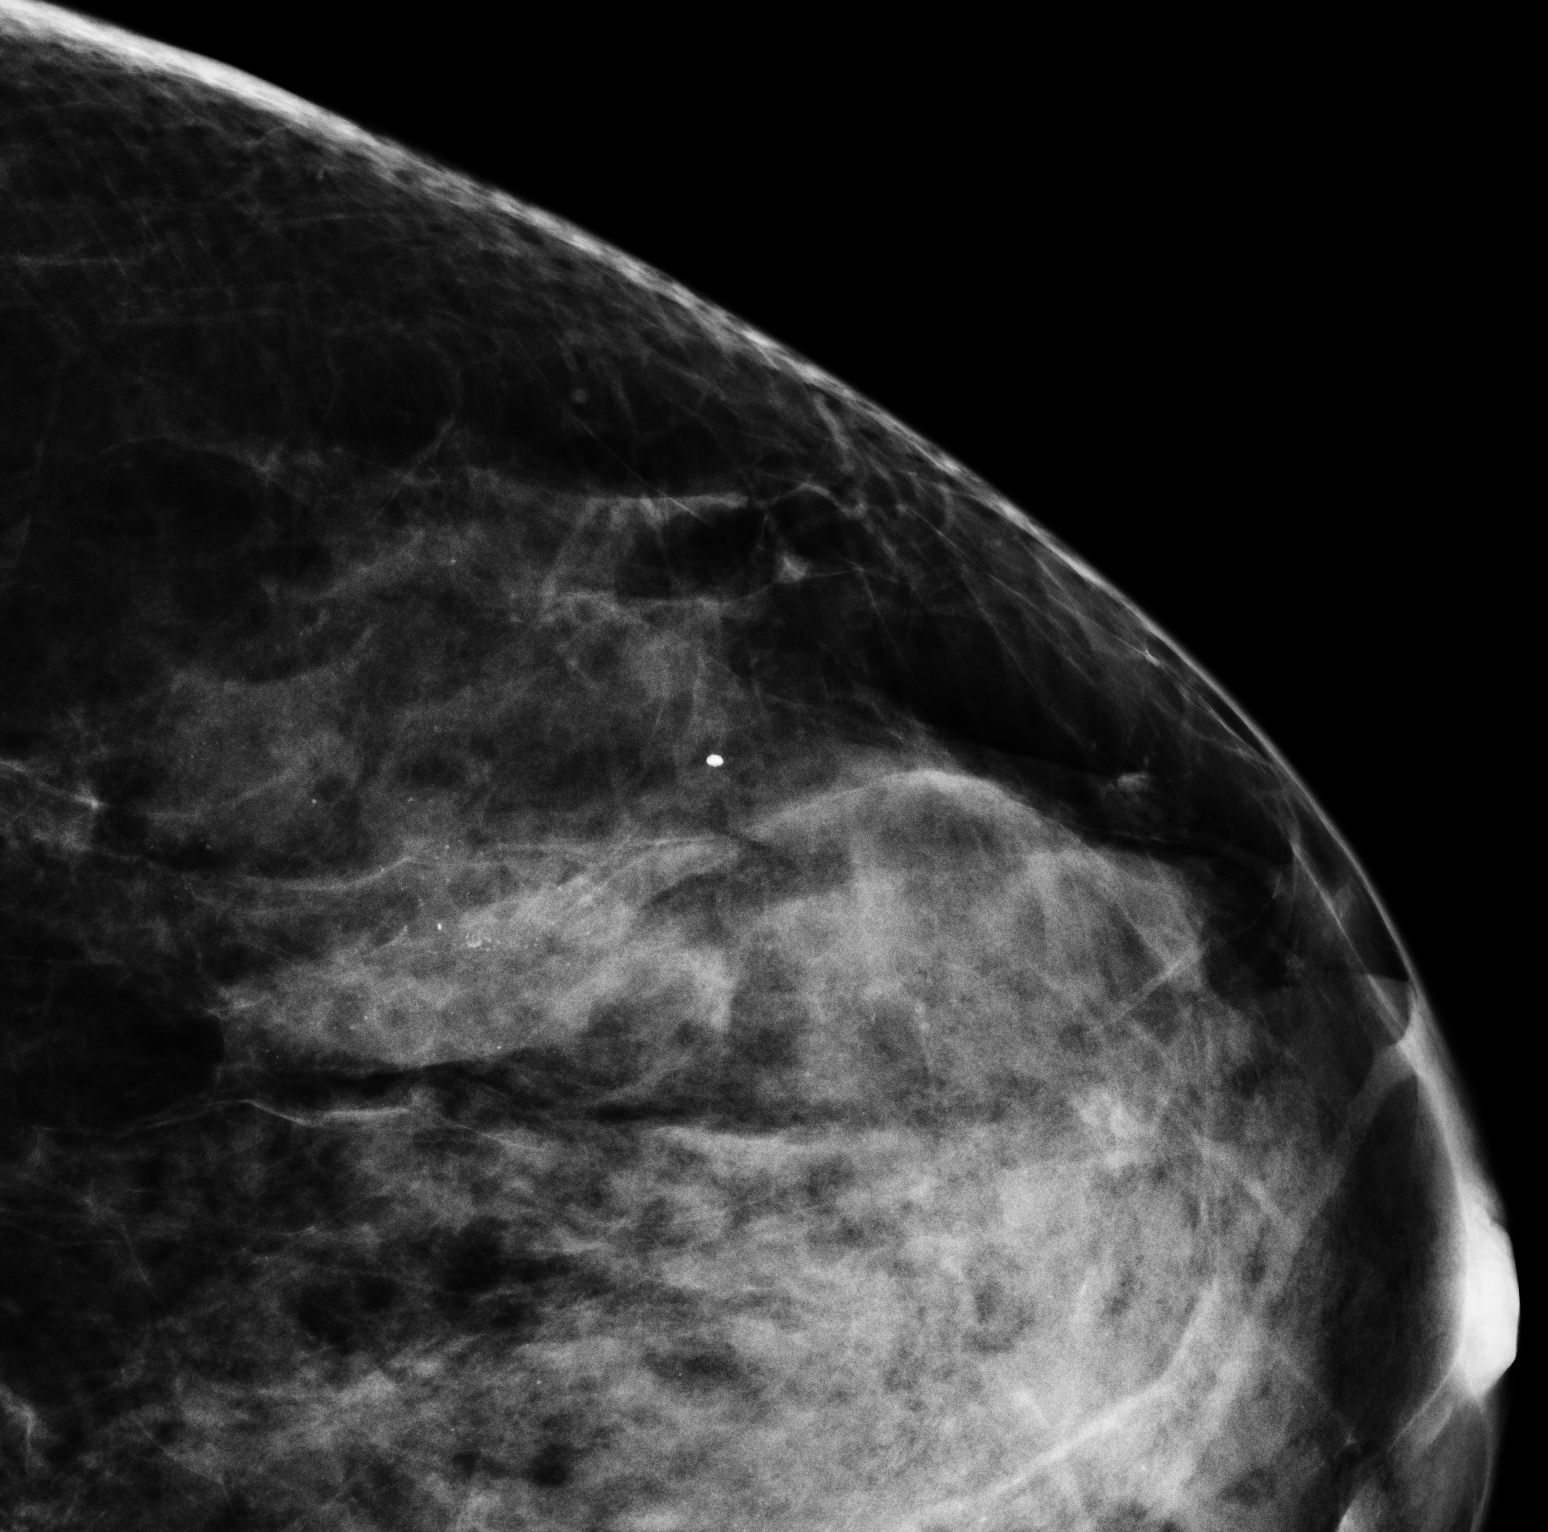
This image is cropped from a mammogram.
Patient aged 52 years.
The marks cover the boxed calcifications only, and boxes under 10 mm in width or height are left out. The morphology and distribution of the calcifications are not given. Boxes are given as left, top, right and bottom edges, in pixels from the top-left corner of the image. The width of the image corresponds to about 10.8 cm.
Marked: calcifications, at (left=249, top=533, right=814, bottom=1128).
Size of the box: about 40 x 42 mm (width x height).